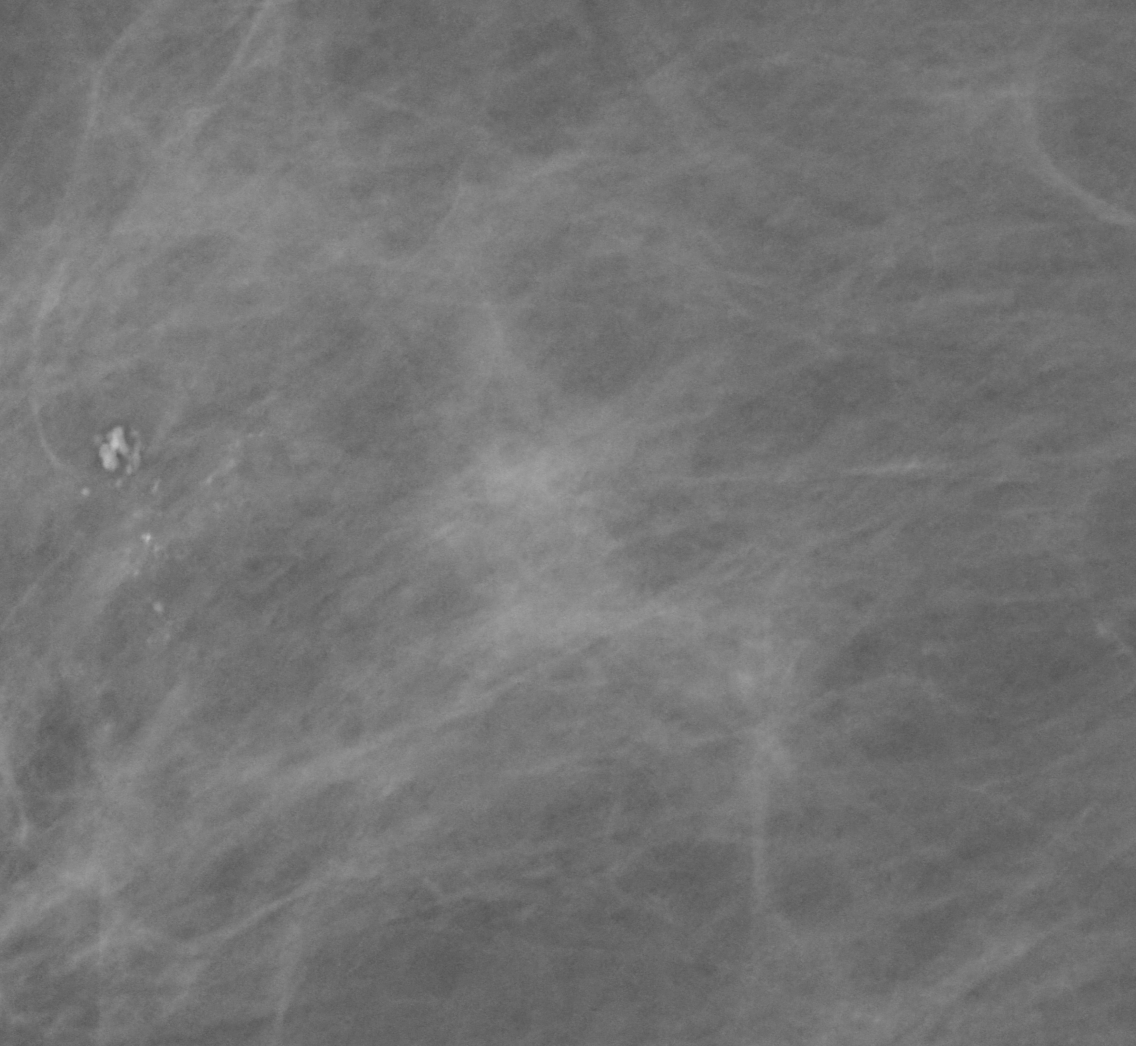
This image is cropped from a mammogram.
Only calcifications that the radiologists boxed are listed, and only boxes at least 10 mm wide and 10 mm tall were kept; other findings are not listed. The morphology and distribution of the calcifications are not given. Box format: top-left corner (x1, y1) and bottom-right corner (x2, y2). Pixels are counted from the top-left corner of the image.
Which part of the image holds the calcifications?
In the image, one box marks calcifications, at {"x1": 44, "y1": 416, "x2": 284, "y2": 689}.